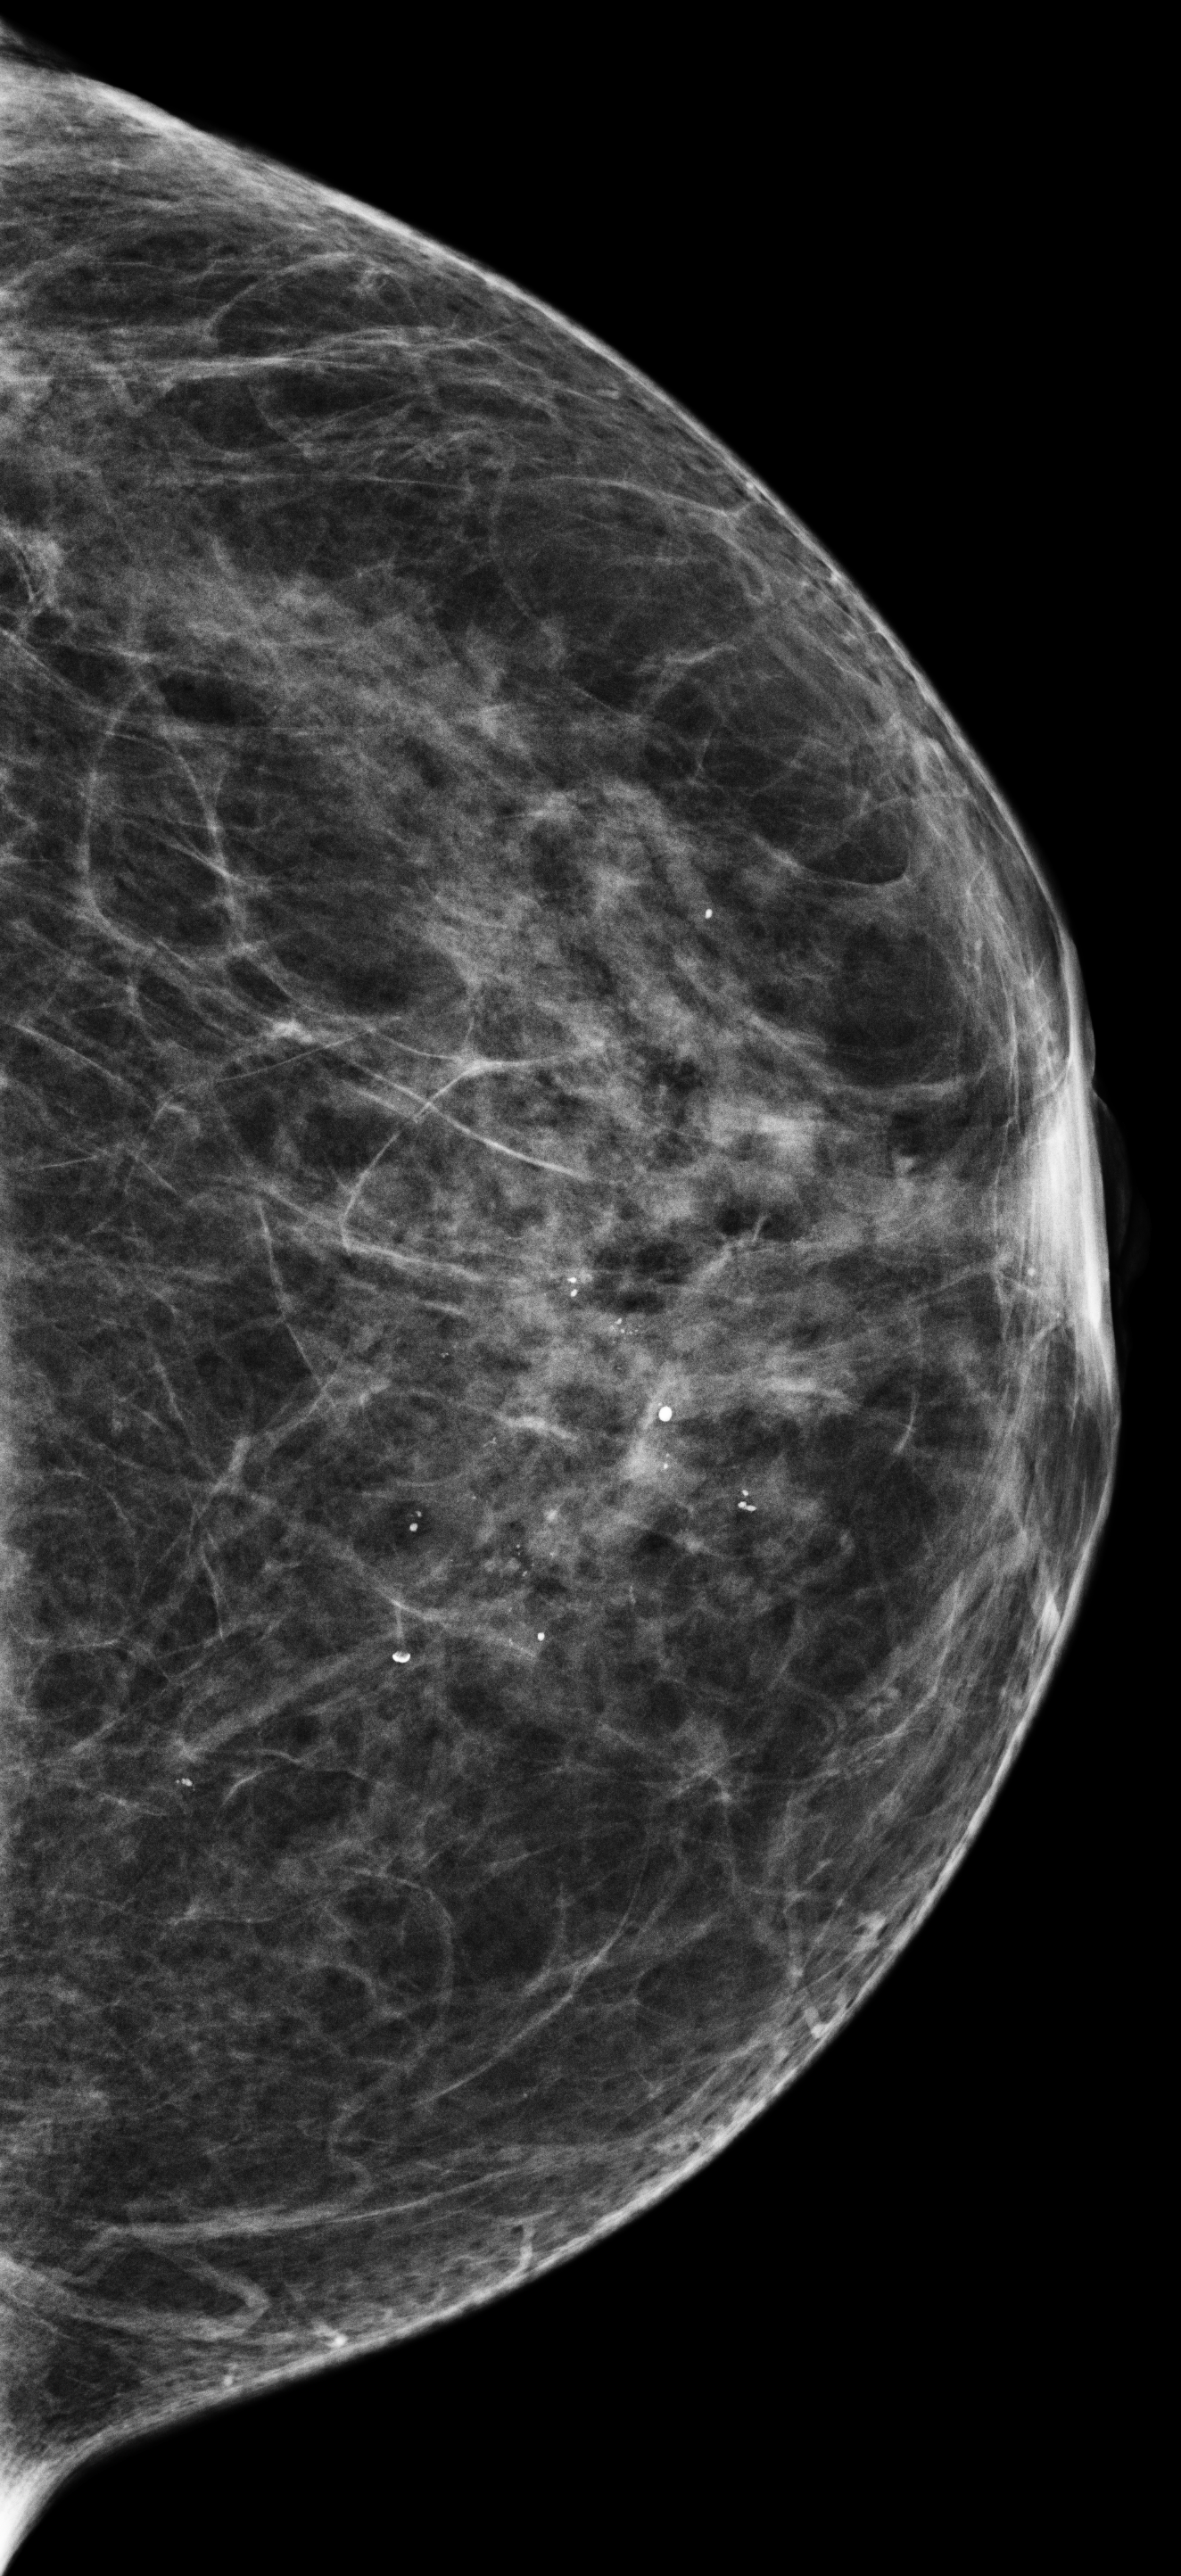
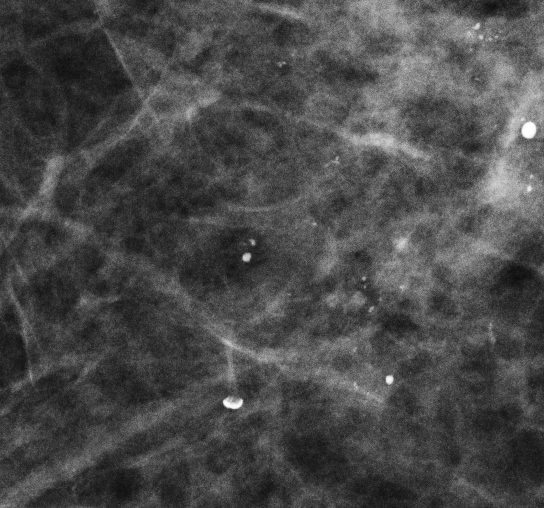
Left craniocaudal mammogram.
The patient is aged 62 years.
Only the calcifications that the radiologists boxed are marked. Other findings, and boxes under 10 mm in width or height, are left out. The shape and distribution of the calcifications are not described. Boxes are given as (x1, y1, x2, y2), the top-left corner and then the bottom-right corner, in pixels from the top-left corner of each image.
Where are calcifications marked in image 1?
Microcalcifications are marked in image 1 (one box): (451, 1497, 594, 1686).
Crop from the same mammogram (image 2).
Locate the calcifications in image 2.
The radiologists marked microcalcifications in image 2: (289, 223, 449, 435).